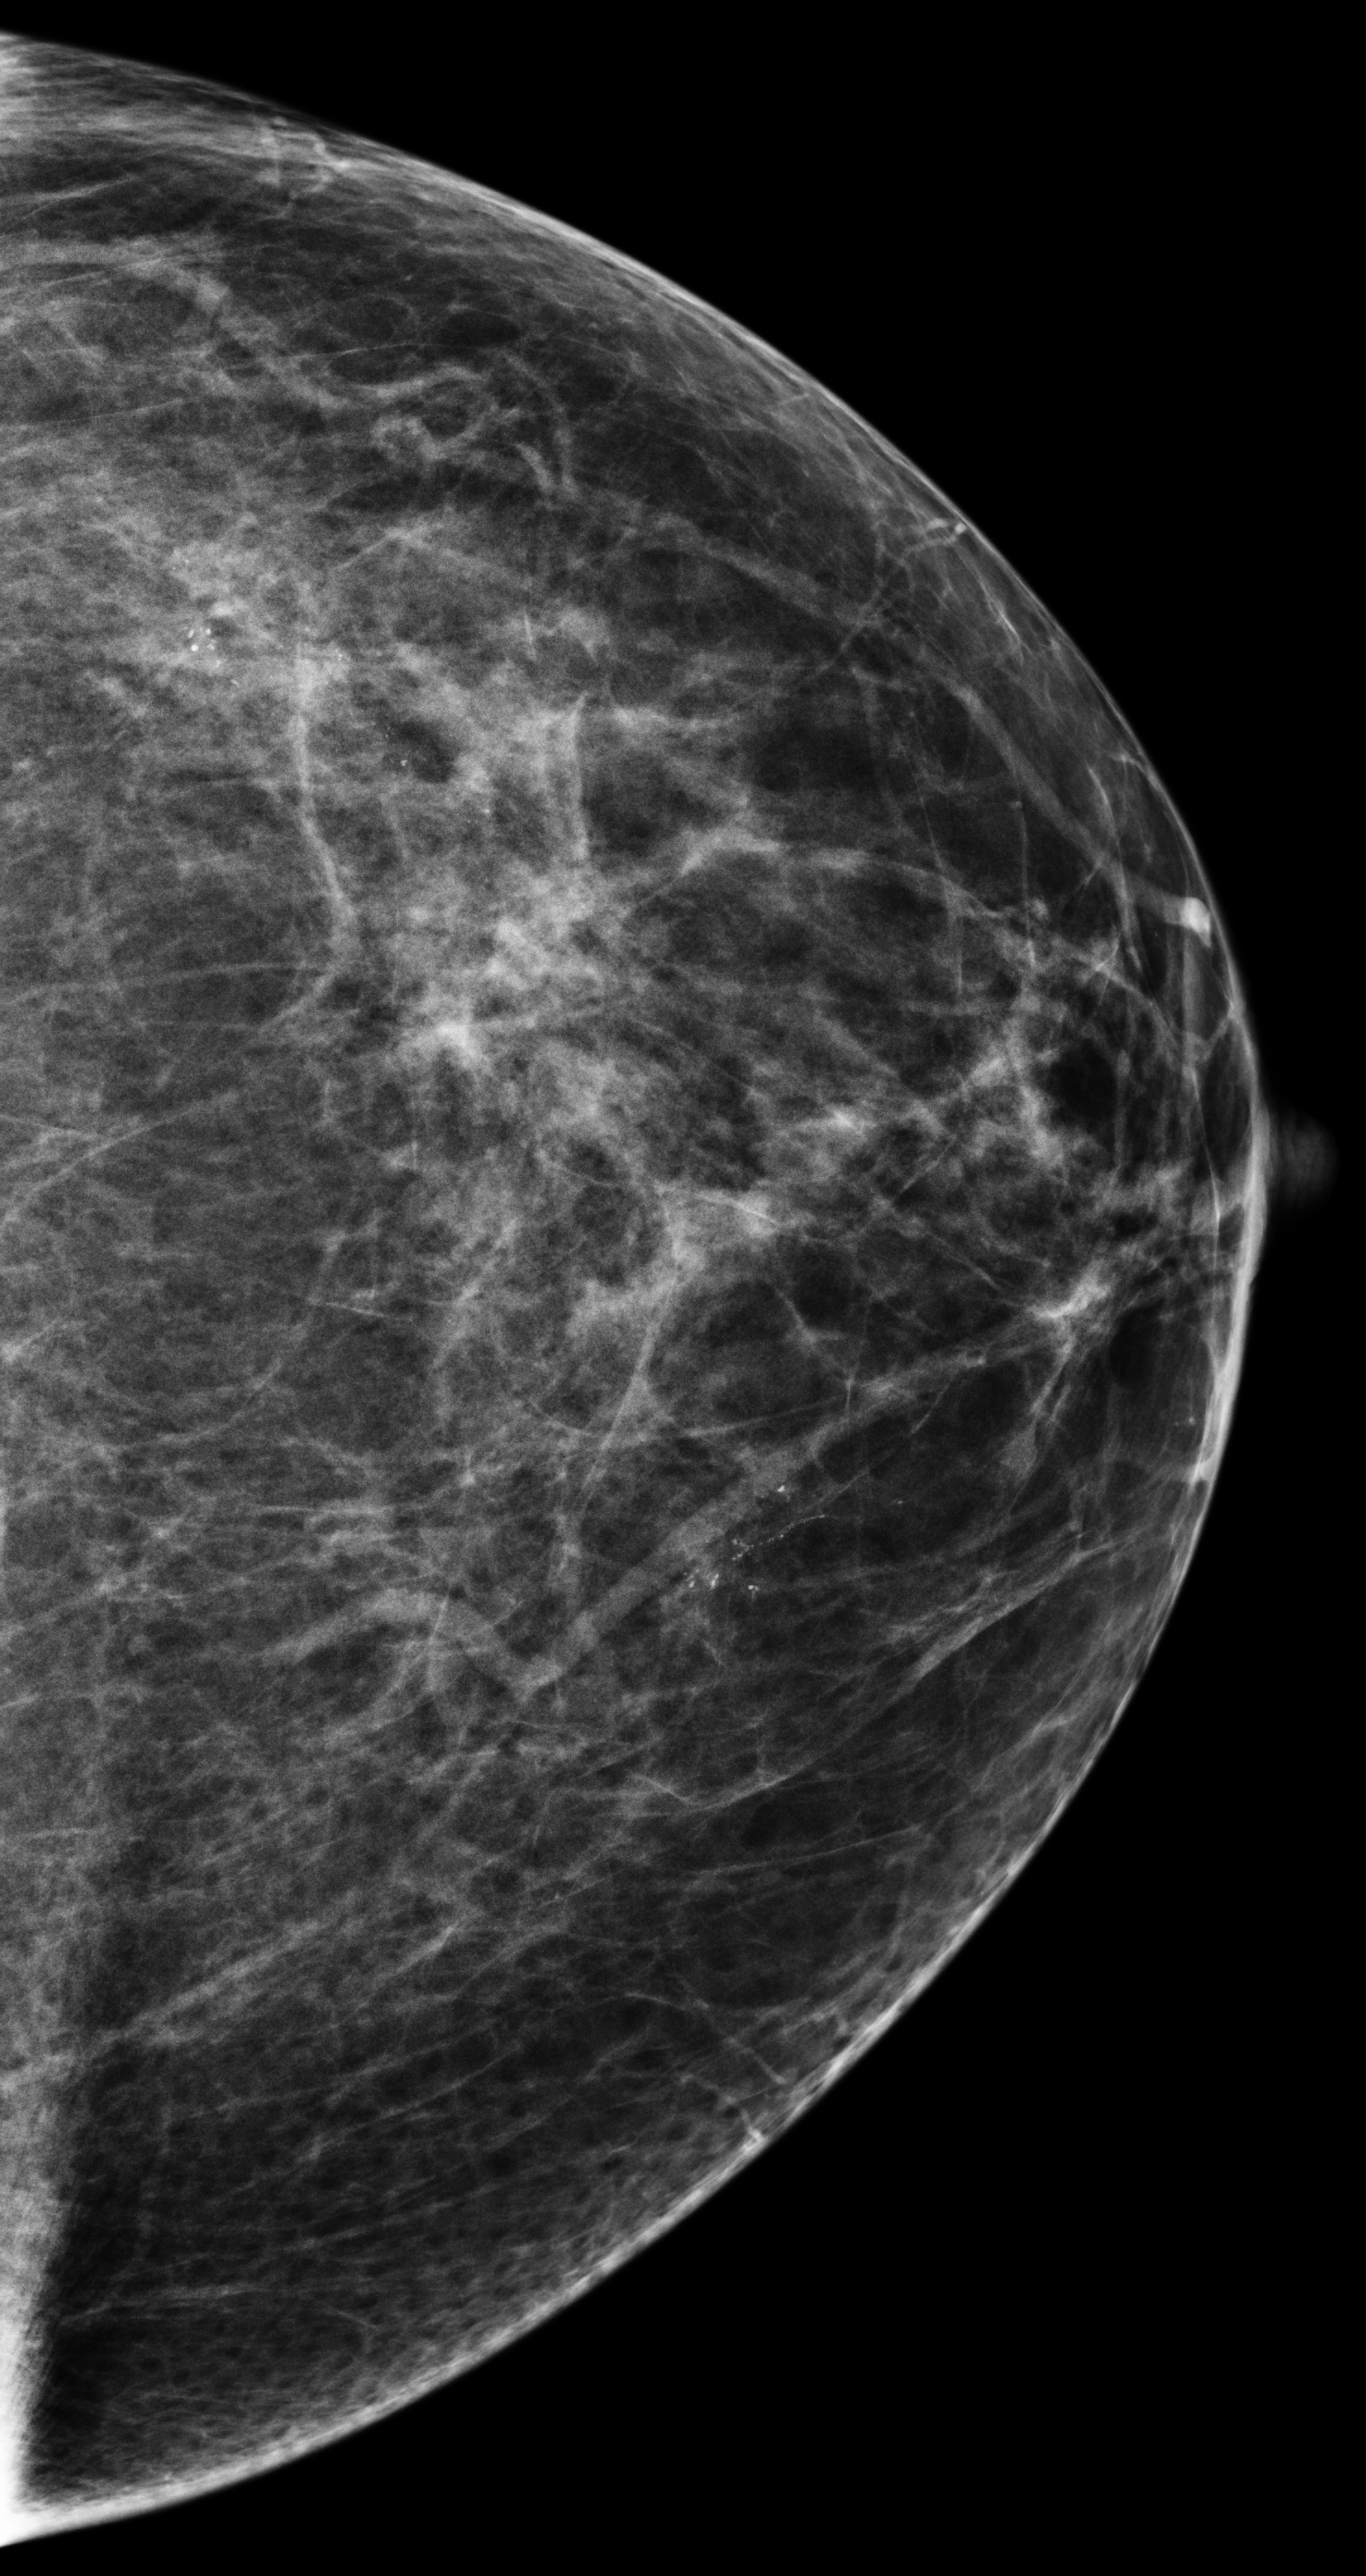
Craniocaudal (CC) view, left breast, digital mammogram.
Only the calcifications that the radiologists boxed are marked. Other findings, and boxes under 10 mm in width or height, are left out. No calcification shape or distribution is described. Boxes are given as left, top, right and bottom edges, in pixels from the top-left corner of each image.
{"image": 1, "finding": "microcalcifications", "boxes": [{"left": 143, "top": 542, "right": 393, "bottom": 721}, {"left": 667, "top": 1454, "right": 947, "bottom": 1603}]}
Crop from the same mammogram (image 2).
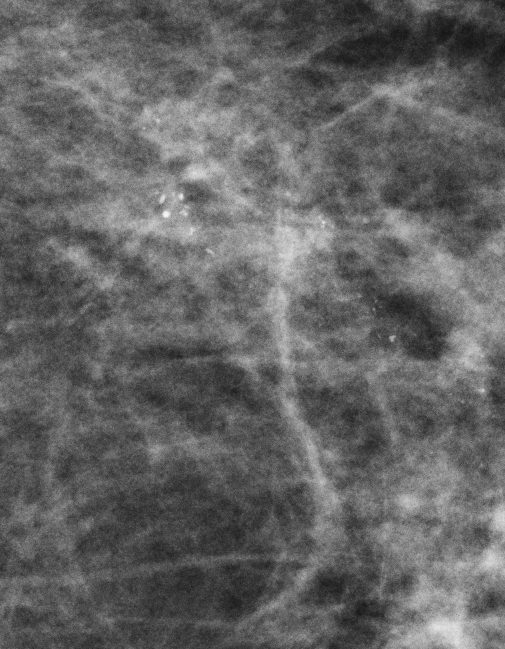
{"image": 2, "finding": "microcalcifications", "boxes": [{"left": 110, "top": 100, "right": 381, "bottom": 293}]}
{"image": 2, "shows_boxes_of_image_1": "first"}
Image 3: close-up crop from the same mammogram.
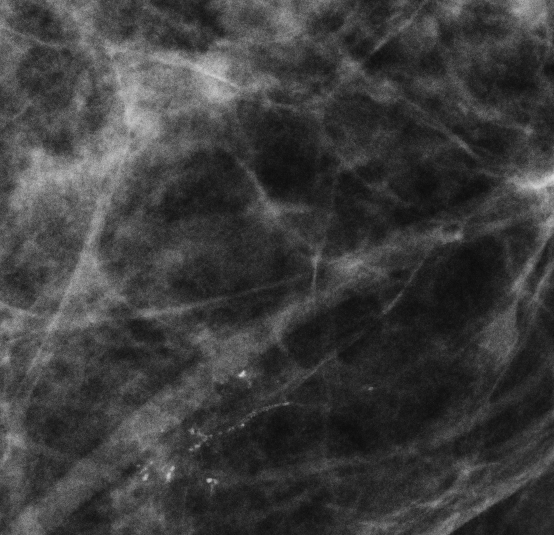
{"image": 3, "finding": "microcalcifications", "boxes": [{"left": 119, "top": 336, "right": 421, "bottom": 497}]}
{"image": 3, "shows_boxes_of_image_1": "second"}